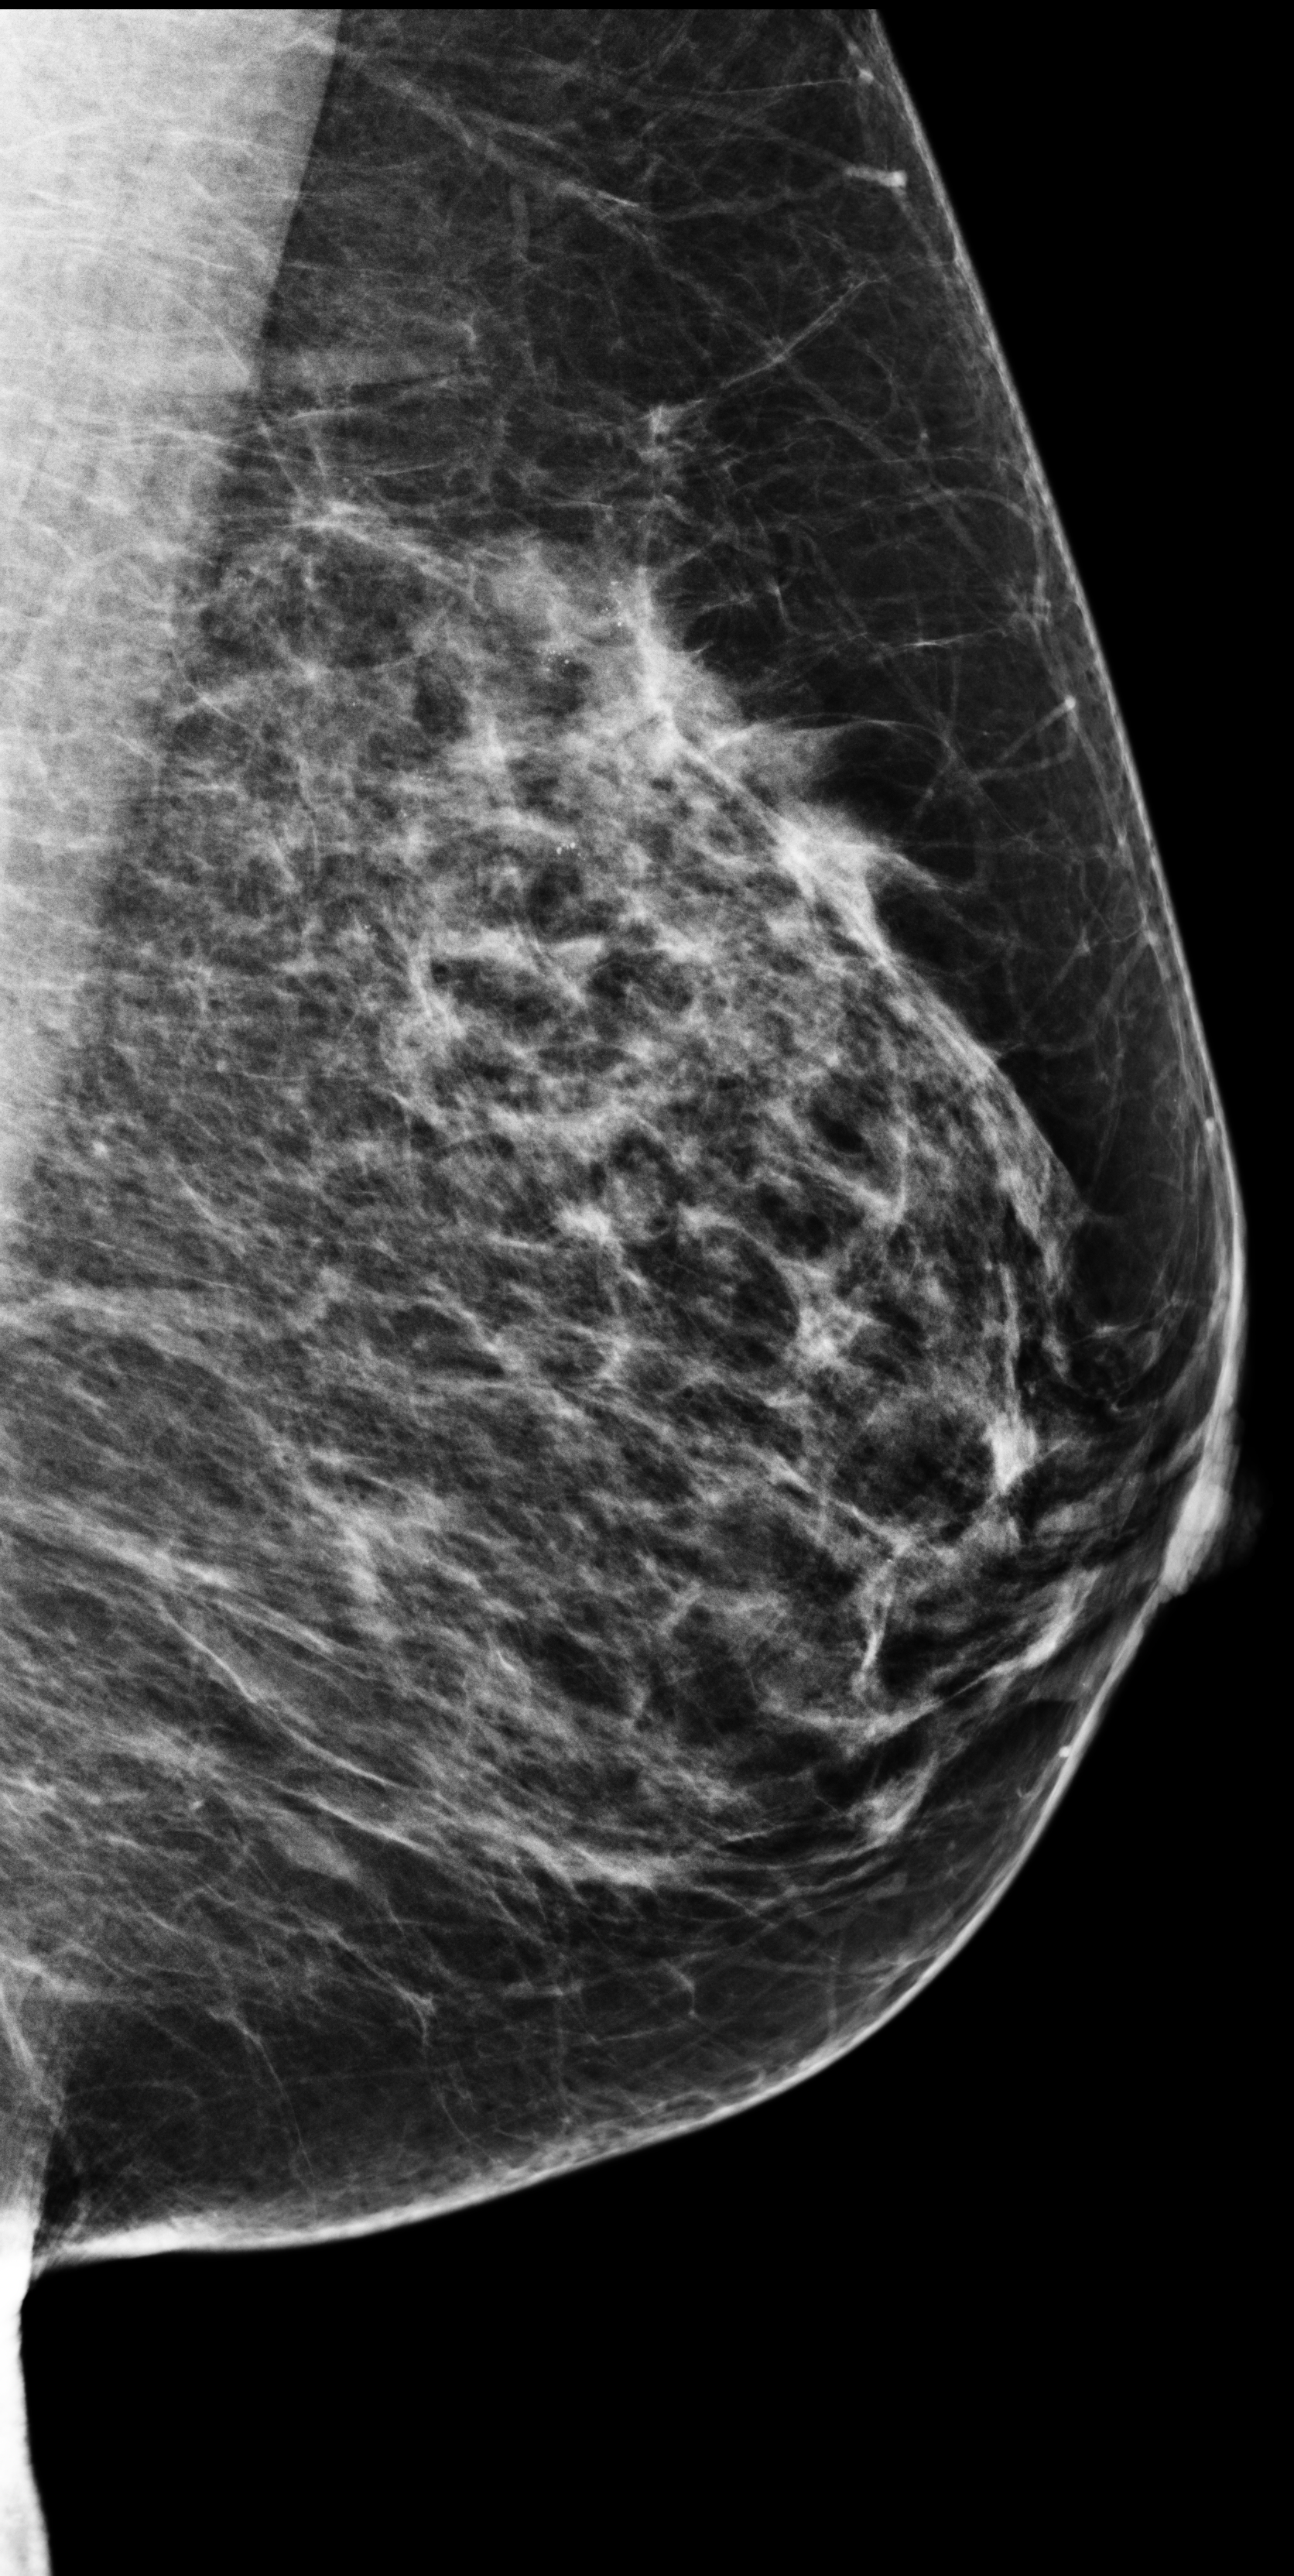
MLO view, left breast, digital mammogram.
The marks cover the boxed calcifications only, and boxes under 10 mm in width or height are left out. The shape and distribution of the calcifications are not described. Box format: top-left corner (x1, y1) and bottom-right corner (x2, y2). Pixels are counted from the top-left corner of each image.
In image 1, one box marks microcalcifications, at (x1=528, y1=496, x2=732, y2=899).
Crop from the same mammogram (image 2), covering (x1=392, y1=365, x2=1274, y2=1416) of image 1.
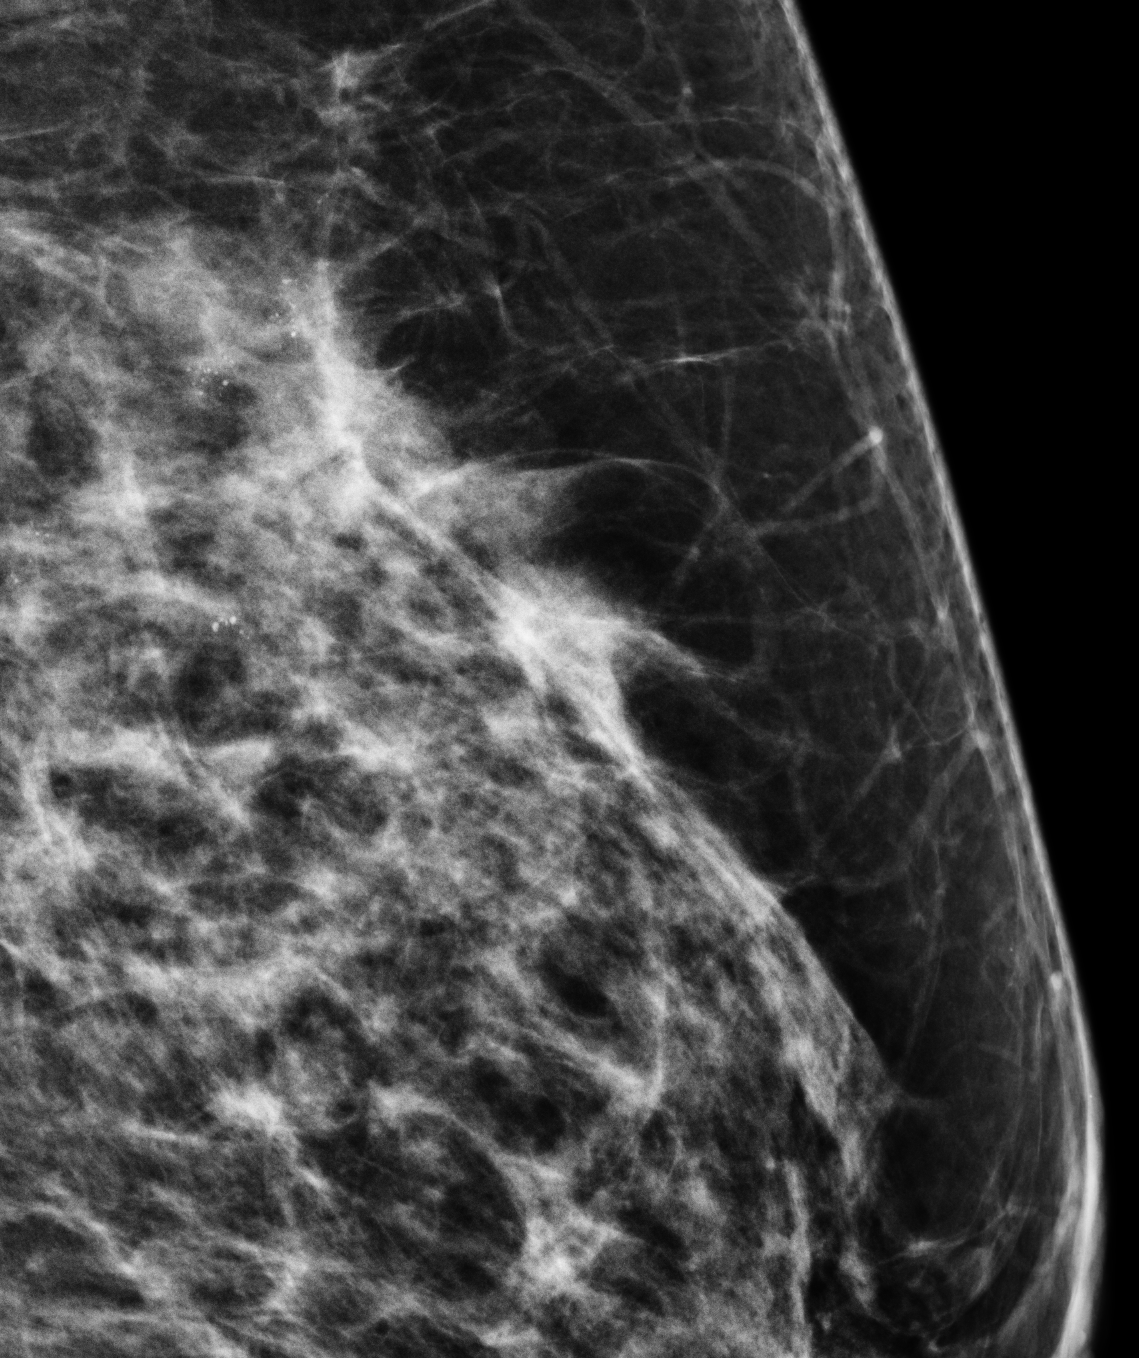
Within this crop (image 2) the box around the marked calcifications lies at (x1=175, y1=169, x2=439, y2=690).